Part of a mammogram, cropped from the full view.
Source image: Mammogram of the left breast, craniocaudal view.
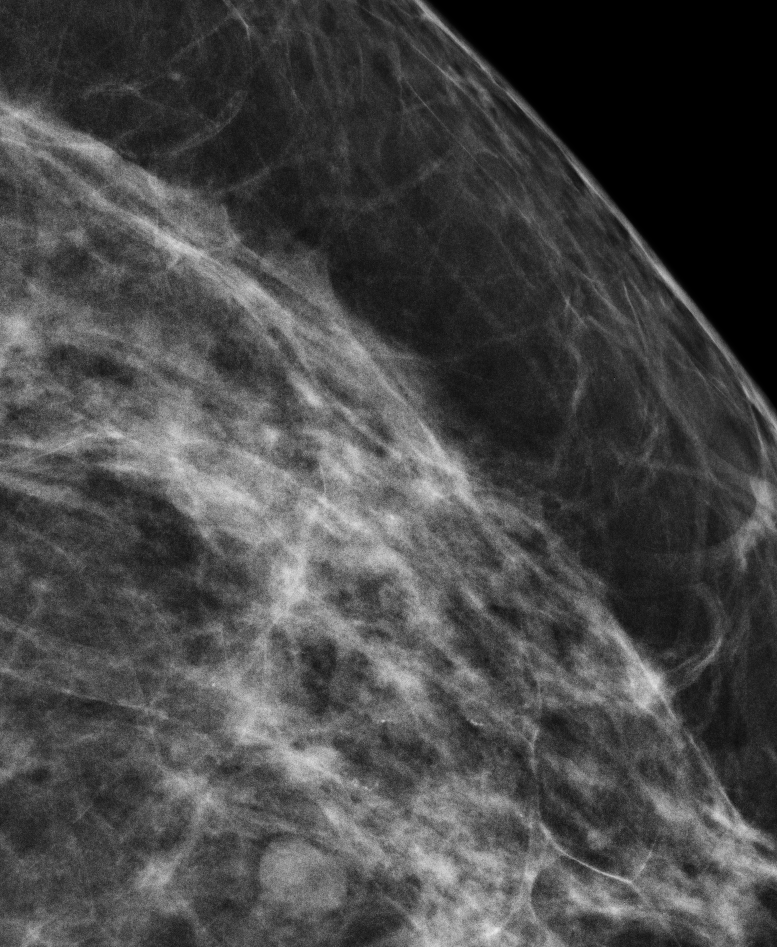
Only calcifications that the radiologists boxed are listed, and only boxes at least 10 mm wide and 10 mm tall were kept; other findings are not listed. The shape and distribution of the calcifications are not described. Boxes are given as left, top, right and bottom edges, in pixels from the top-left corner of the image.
{"finding": "microcalcifications", "boxes": [{"left": 232, "top": 704, "right": 508, "bottom": 855}]}